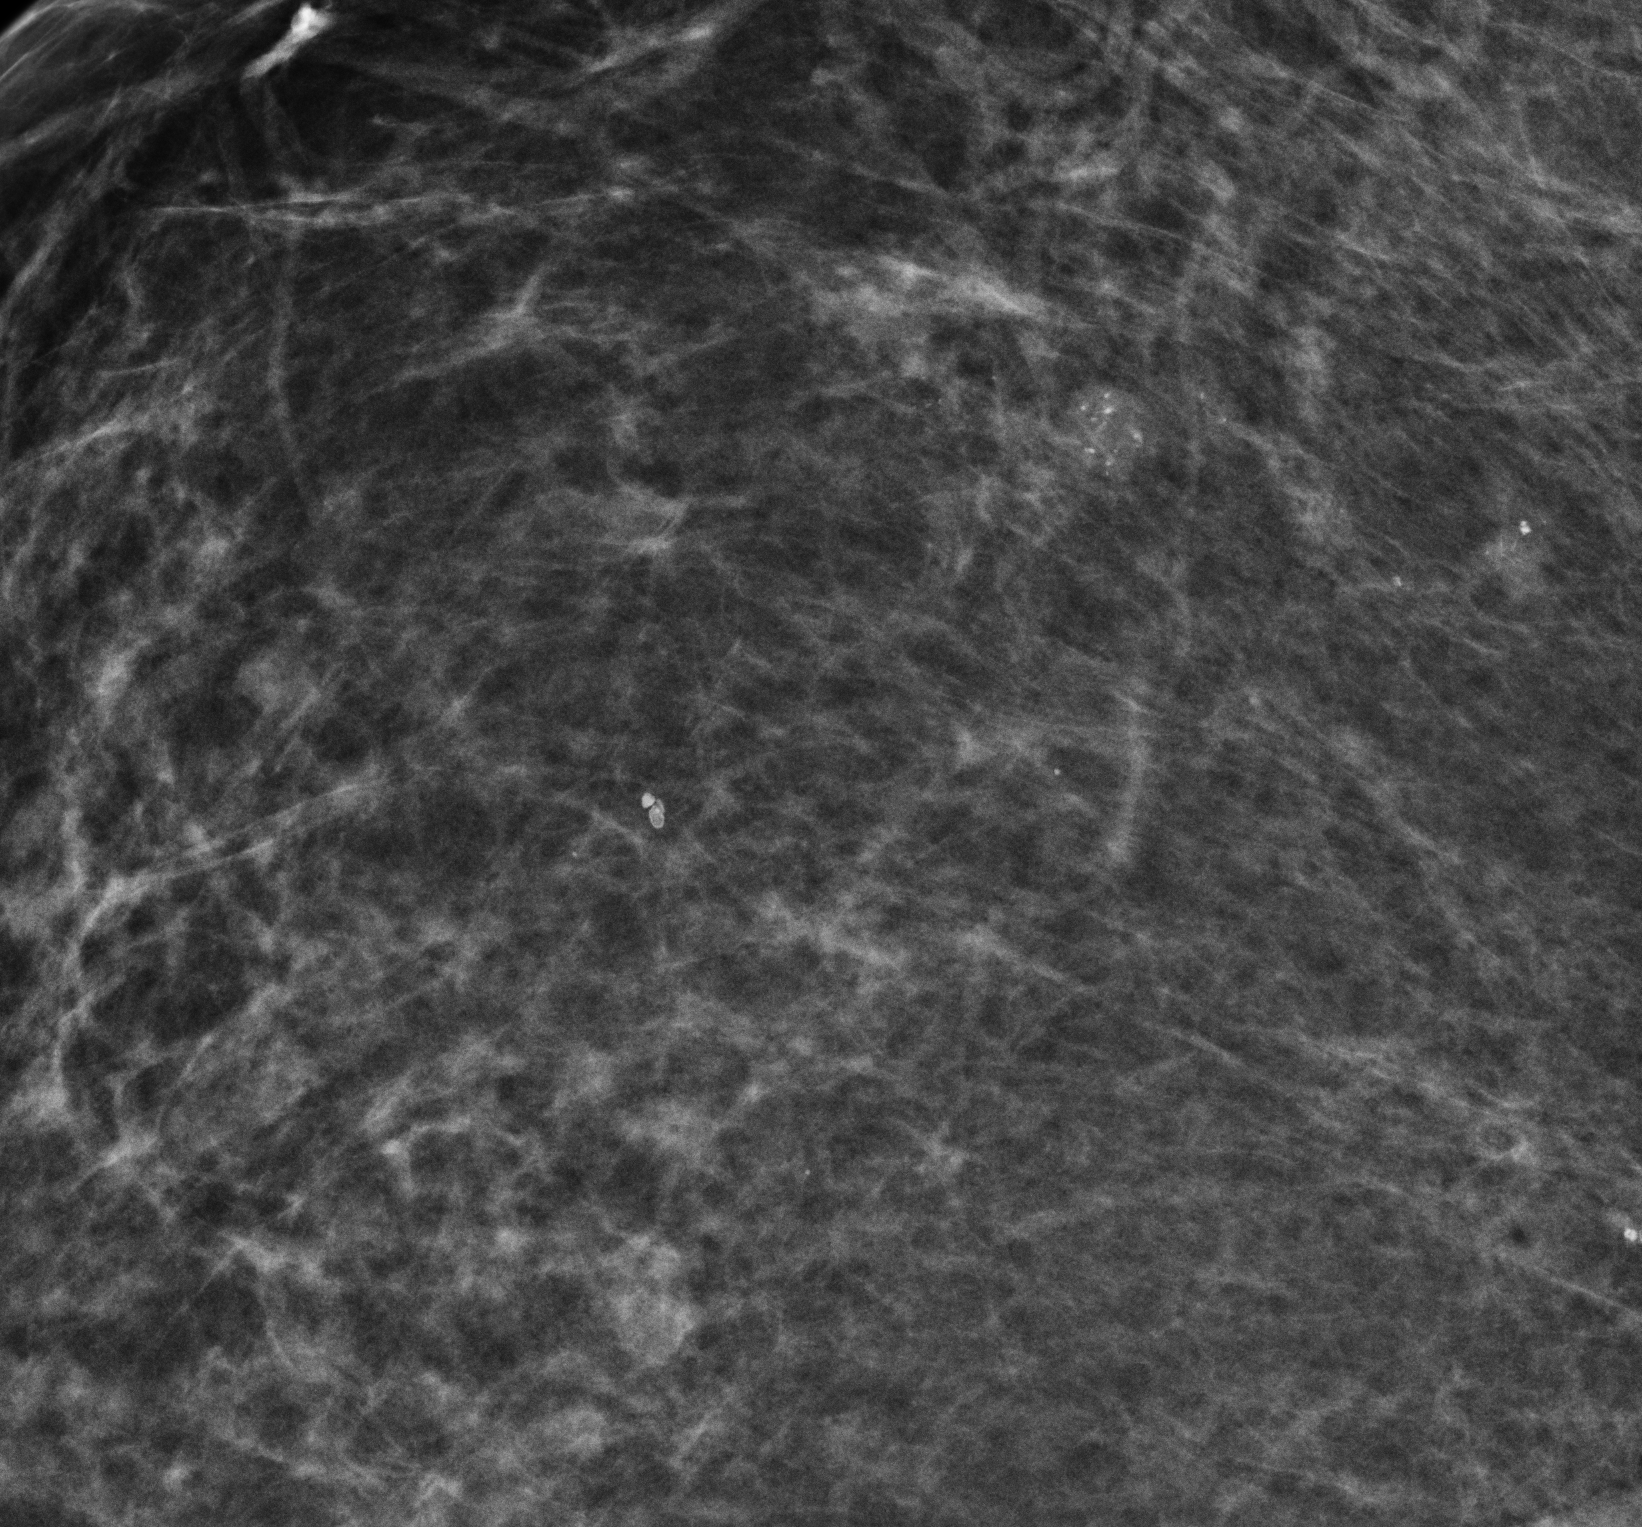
Part of a mammogram, cropped from the full view.
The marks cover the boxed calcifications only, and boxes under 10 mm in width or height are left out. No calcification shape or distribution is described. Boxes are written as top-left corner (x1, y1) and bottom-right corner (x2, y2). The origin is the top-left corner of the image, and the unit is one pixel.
{"finding": "microcalcifications", "boxes": [{"x1": 1058, "y1": 369, "x2": 1575, "y2": 641}]}